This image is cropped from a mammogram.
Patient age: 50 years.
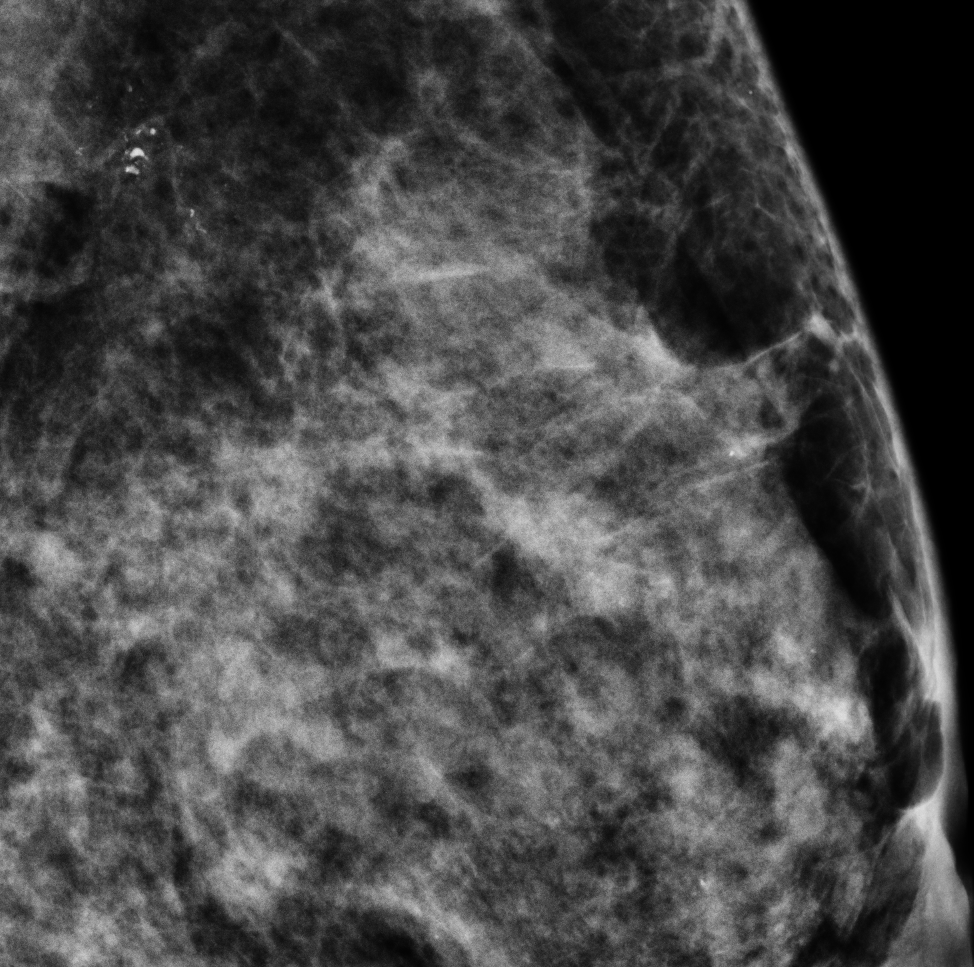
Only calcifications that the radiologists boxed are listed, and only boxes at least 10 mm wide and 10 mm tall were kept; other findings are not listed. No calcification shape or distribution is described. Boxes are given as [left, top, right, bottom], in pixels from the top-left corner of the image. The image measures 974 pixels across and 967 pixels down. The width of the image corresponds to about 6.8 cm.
Calcifications are marked (one box): [55, 85, 223, 251].
The box measures about 12 x 12 mm (width x height).